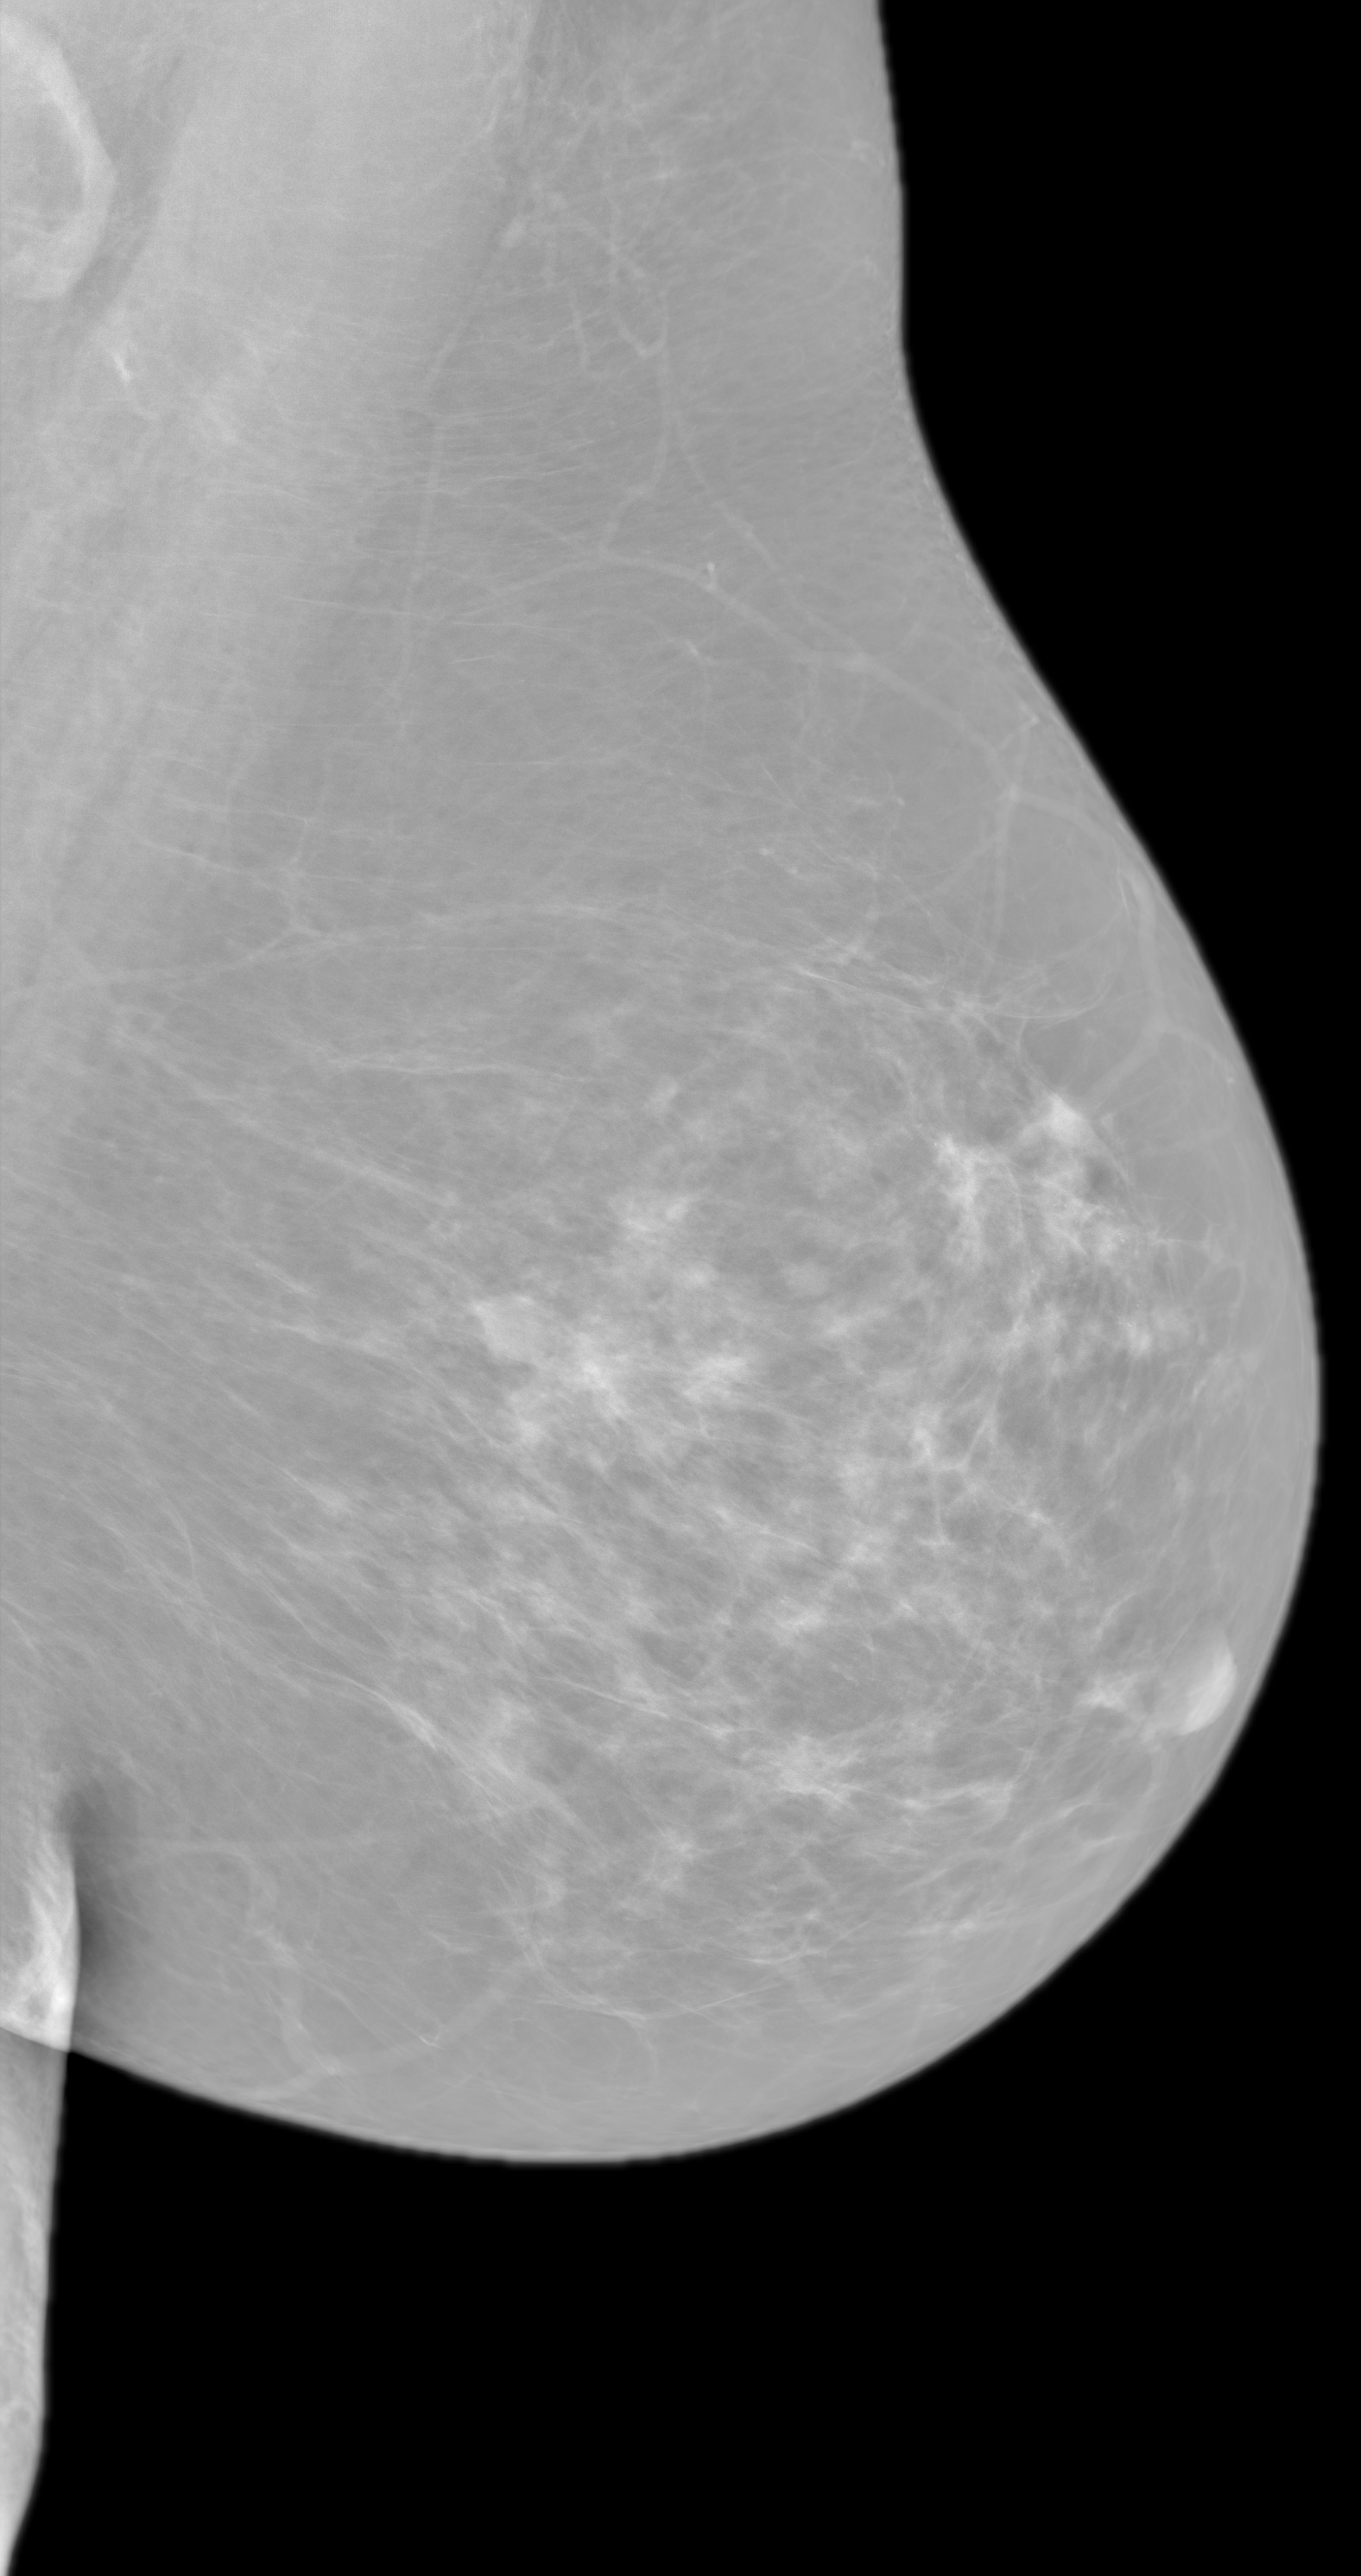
Mammogram of the left breast, mediolateral oblique (MLO) view.
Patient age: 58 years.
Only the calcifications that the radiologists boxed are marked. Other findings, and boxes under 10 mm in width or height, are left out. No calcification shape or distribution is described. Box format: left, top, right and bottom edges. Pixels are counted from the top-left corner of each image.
{"image": 1, "finding": "microcalcifications", "boxes": [{"left": 847, "top": 1113, "right": 1201, "bottom": 1385}]}
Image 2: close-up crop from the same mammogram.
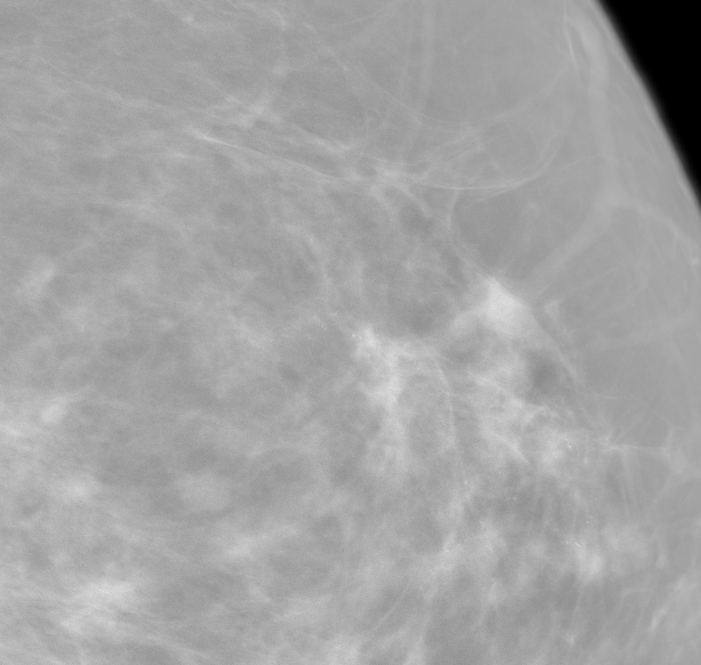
{"image": 2, "finding": "microcalcifications", "boxes": [{"left": 251, "top": 299, "right": 661, "bottom": 614}]}